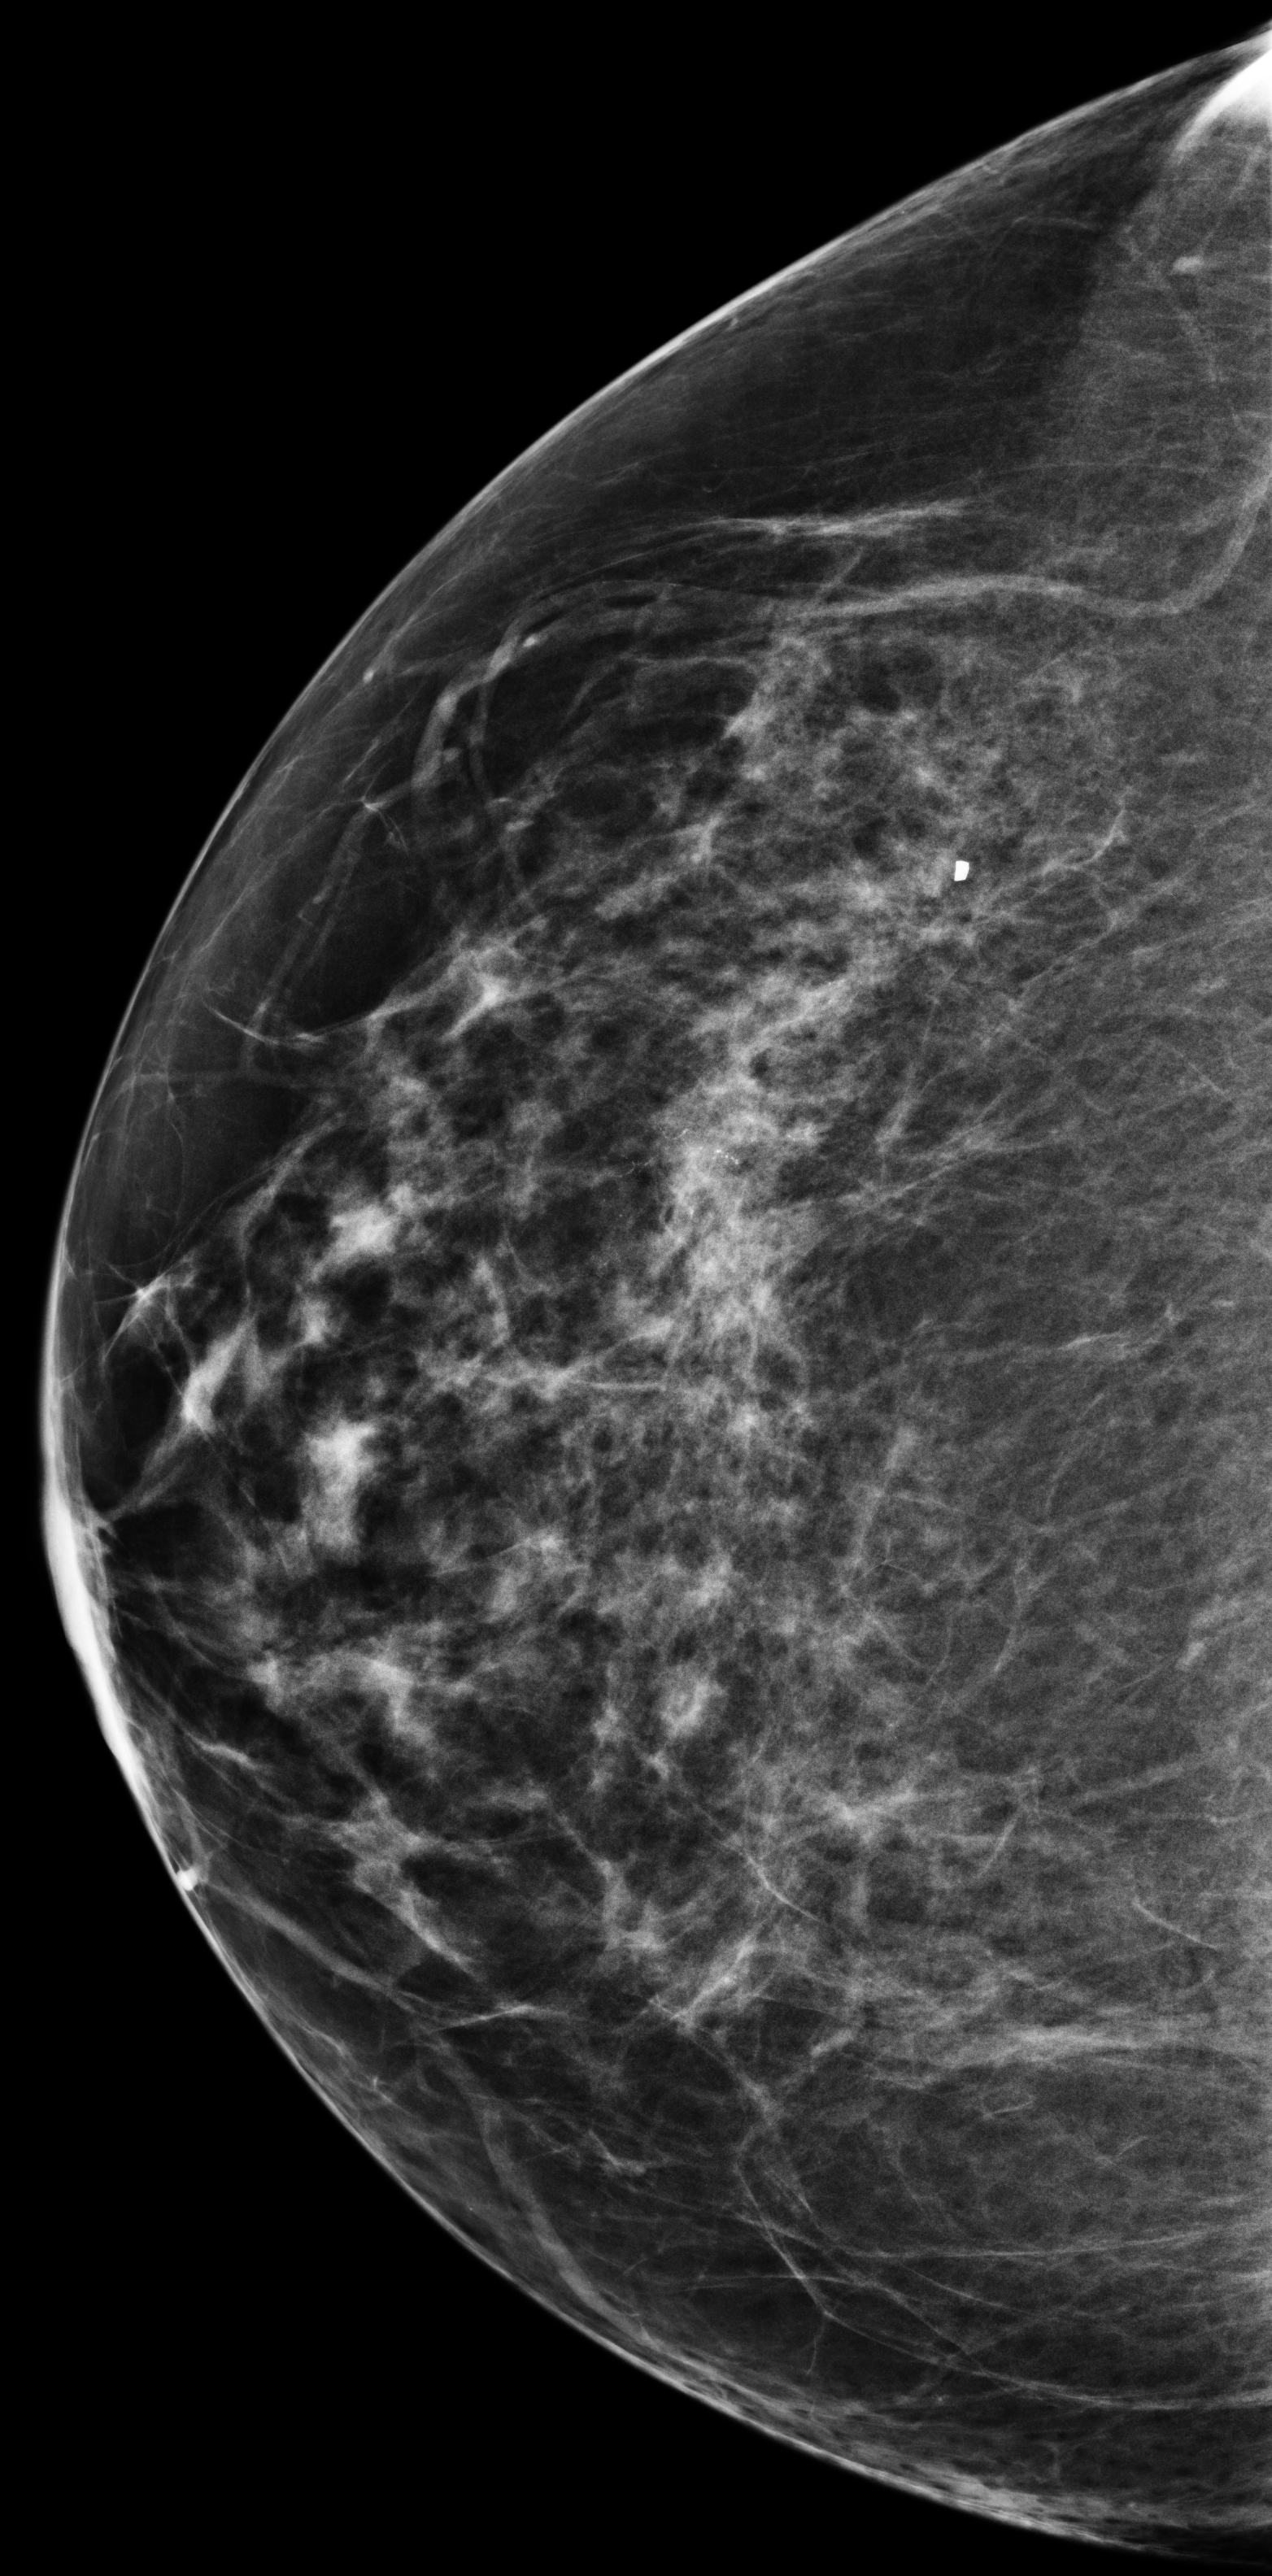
Craniocaudal view, right breast, digital mammogram.
Acquired on a Hologic unit.
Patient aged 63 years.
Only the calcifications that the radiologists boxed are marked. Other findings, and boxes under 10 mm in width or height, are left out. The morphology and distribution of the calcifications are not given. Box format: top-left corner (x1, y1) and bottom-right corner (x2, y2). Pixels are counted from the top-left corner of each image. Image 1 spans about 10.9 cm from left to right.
In image 1, one box marks microcalcifications, at {"x1": 581, "y1": 1122, "x2": 834, "y2": 1344}.
The box measures about 22 x 19 mm (width x height).
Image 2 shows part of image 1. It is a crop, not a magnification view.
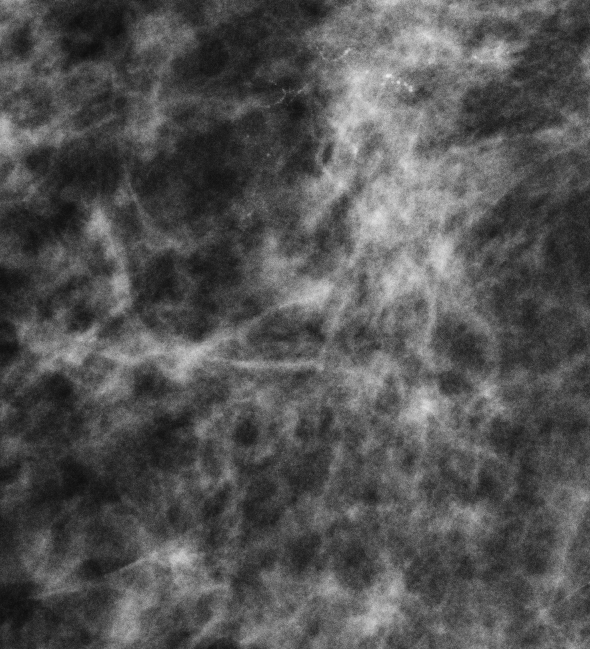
The radiologists marked microcalcifications in image 2: {"x1": 219, "y1": 40, "x2": 530, "y2": 313}.